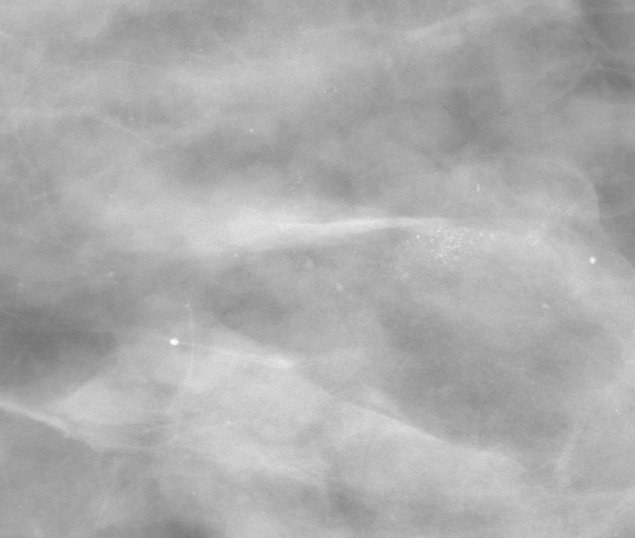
Close-up crop from a mammogram.
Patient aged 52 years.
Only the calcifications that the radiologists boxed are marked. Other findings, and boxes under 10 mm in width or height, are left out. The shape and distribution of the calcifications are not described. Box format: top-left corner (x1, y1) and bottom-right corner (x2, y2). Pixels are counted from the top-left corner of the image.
Marked calcifications: {"x1": 370, "y1": 170, "x2": 526, "y2": 302}